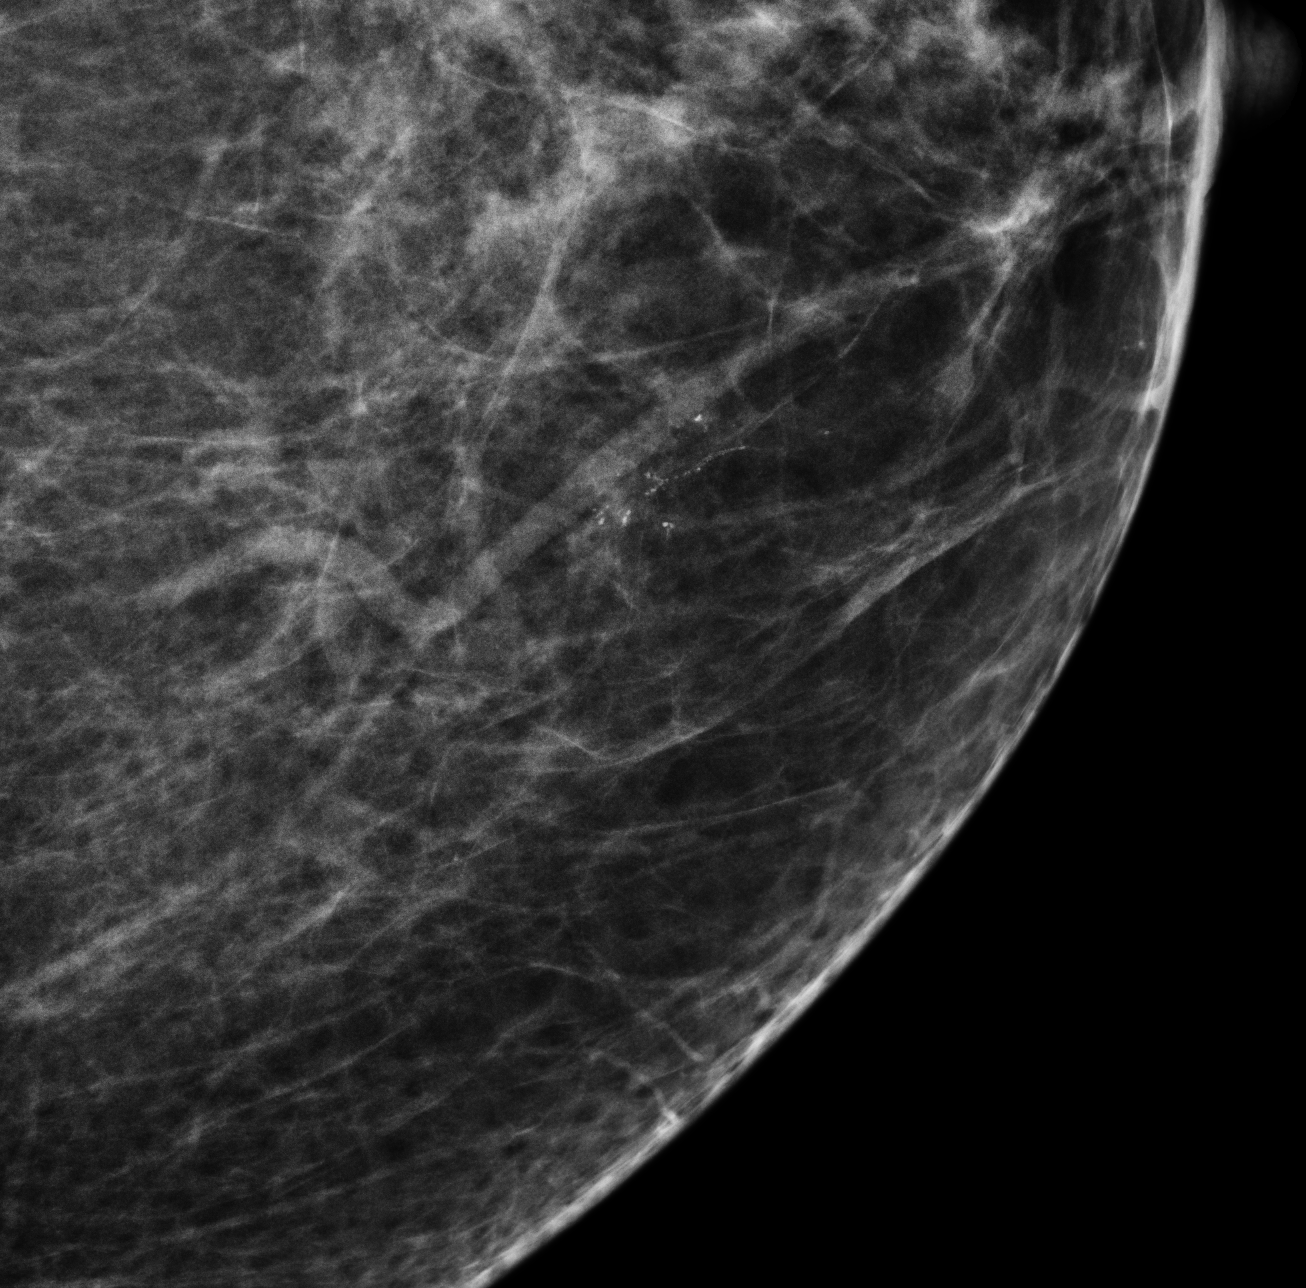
Close-up crop from a mammogram.
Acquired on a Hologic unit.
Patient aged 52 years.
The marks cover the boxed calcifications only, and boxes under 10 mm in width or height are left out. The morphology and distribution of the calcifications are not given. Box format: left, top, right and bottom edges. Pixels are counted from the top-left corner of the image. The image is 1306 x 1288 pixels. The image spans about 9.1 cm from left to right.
In the image, one box marks microcalcifications, at (left=575, top=380, right=877, bottom=541).
Size of the box: about 21 x 11 mm (width x height).